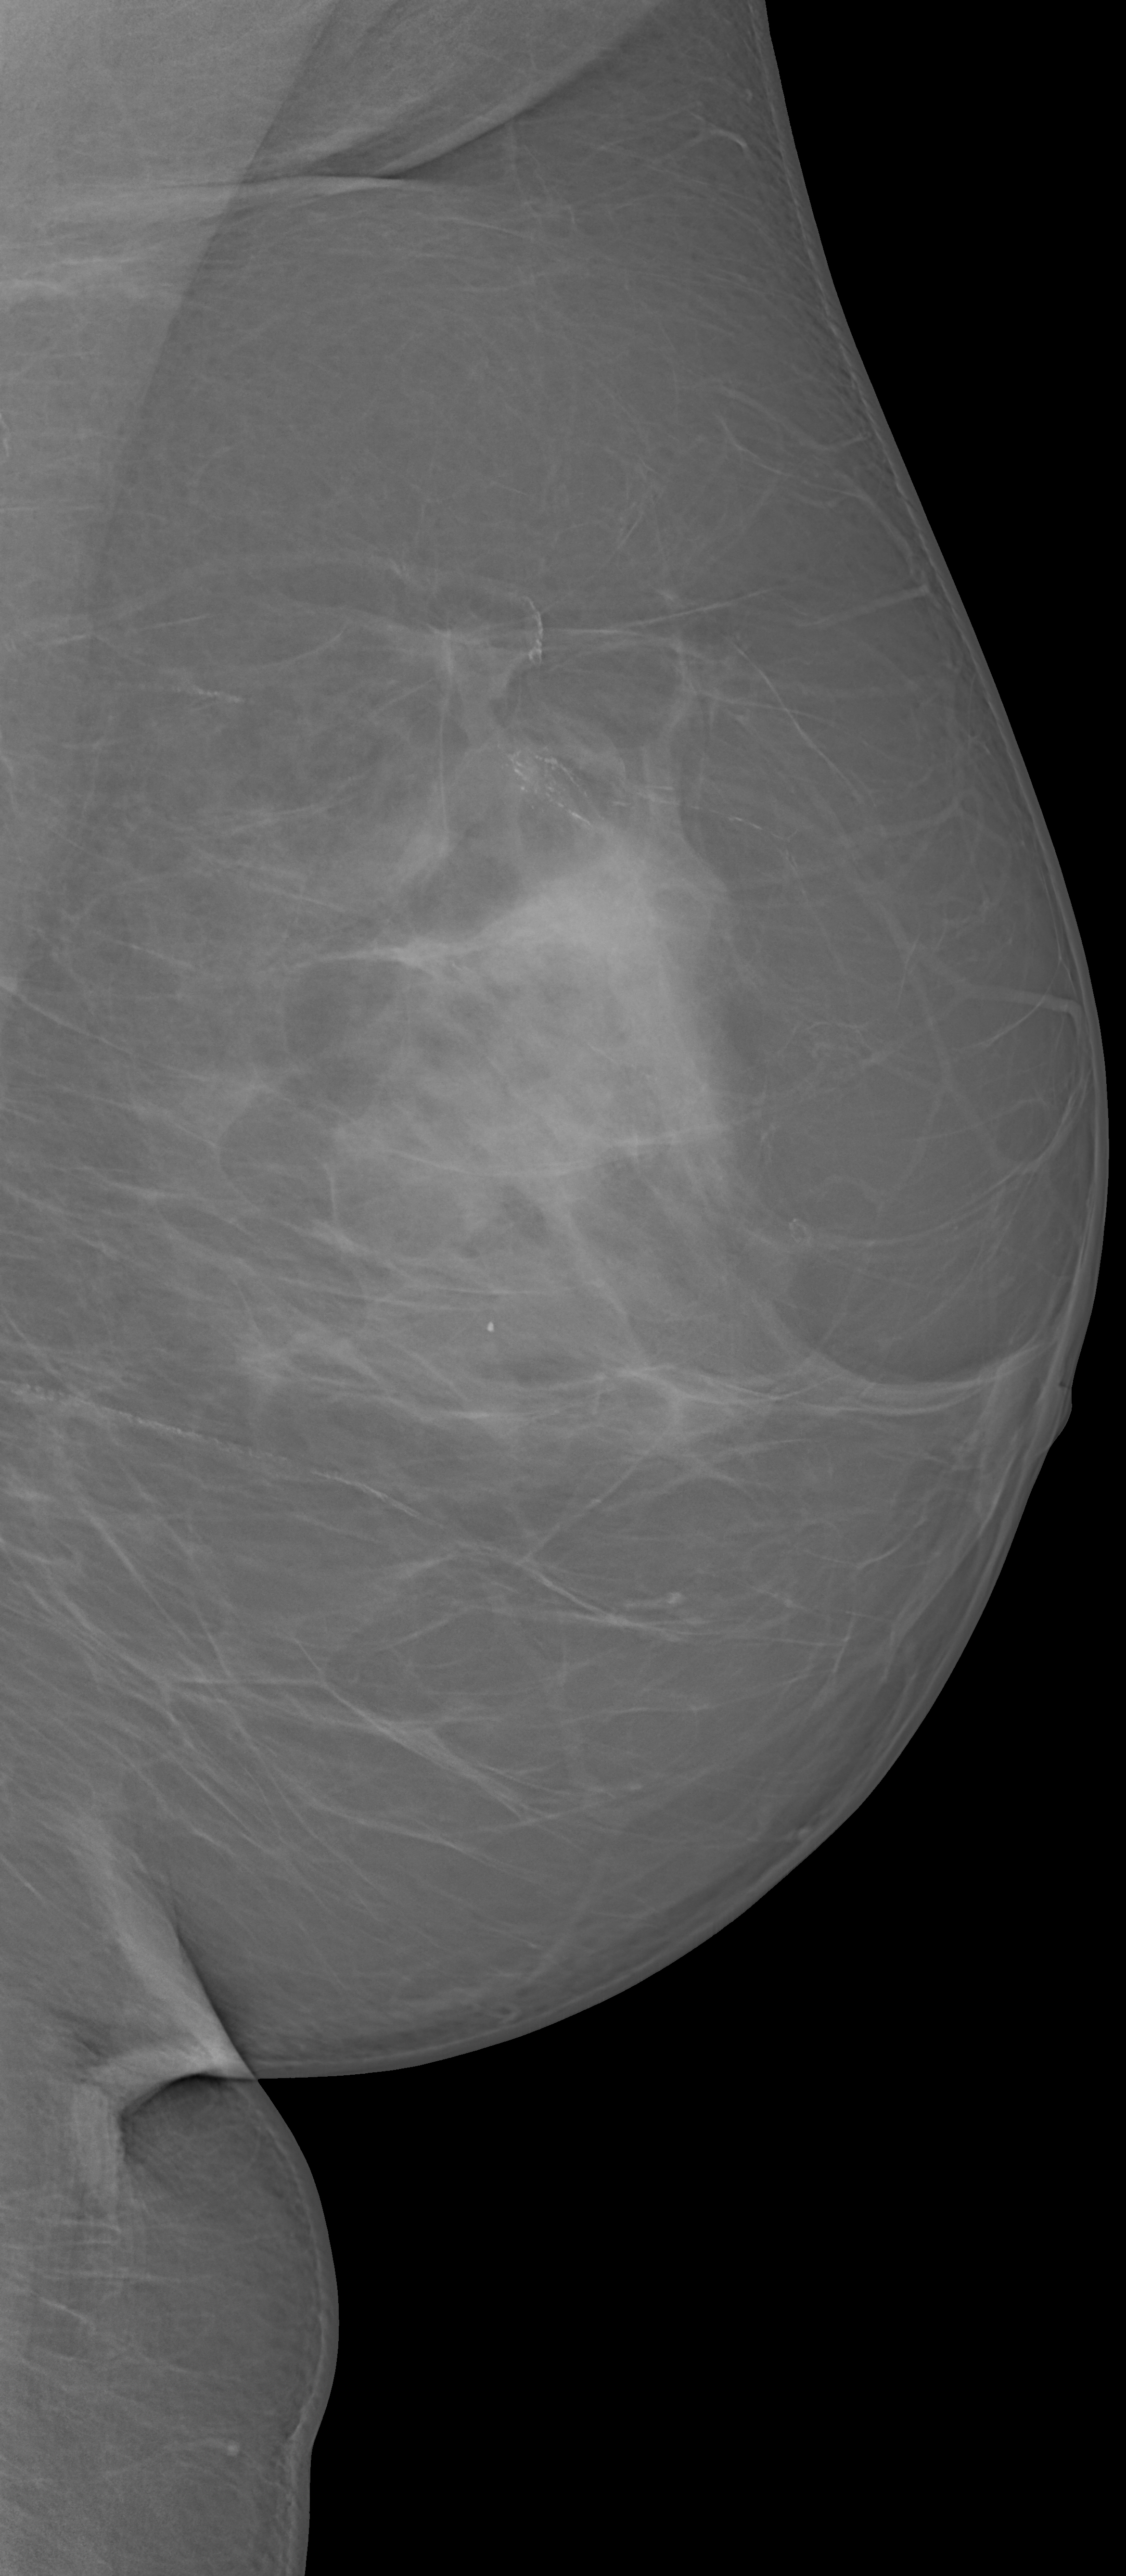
Left MLO mammogram.
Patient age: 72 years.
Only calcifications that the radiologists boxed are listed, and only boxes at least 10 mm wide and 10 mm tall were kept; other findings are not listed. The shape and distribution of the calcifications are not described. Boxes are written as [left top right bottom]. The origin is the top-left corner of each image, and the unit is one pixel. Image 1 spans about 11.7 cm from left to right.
Marked in image 1: calcifications, at [462 730 808 902].
The box measures about 36 x 18 mm (width x height).
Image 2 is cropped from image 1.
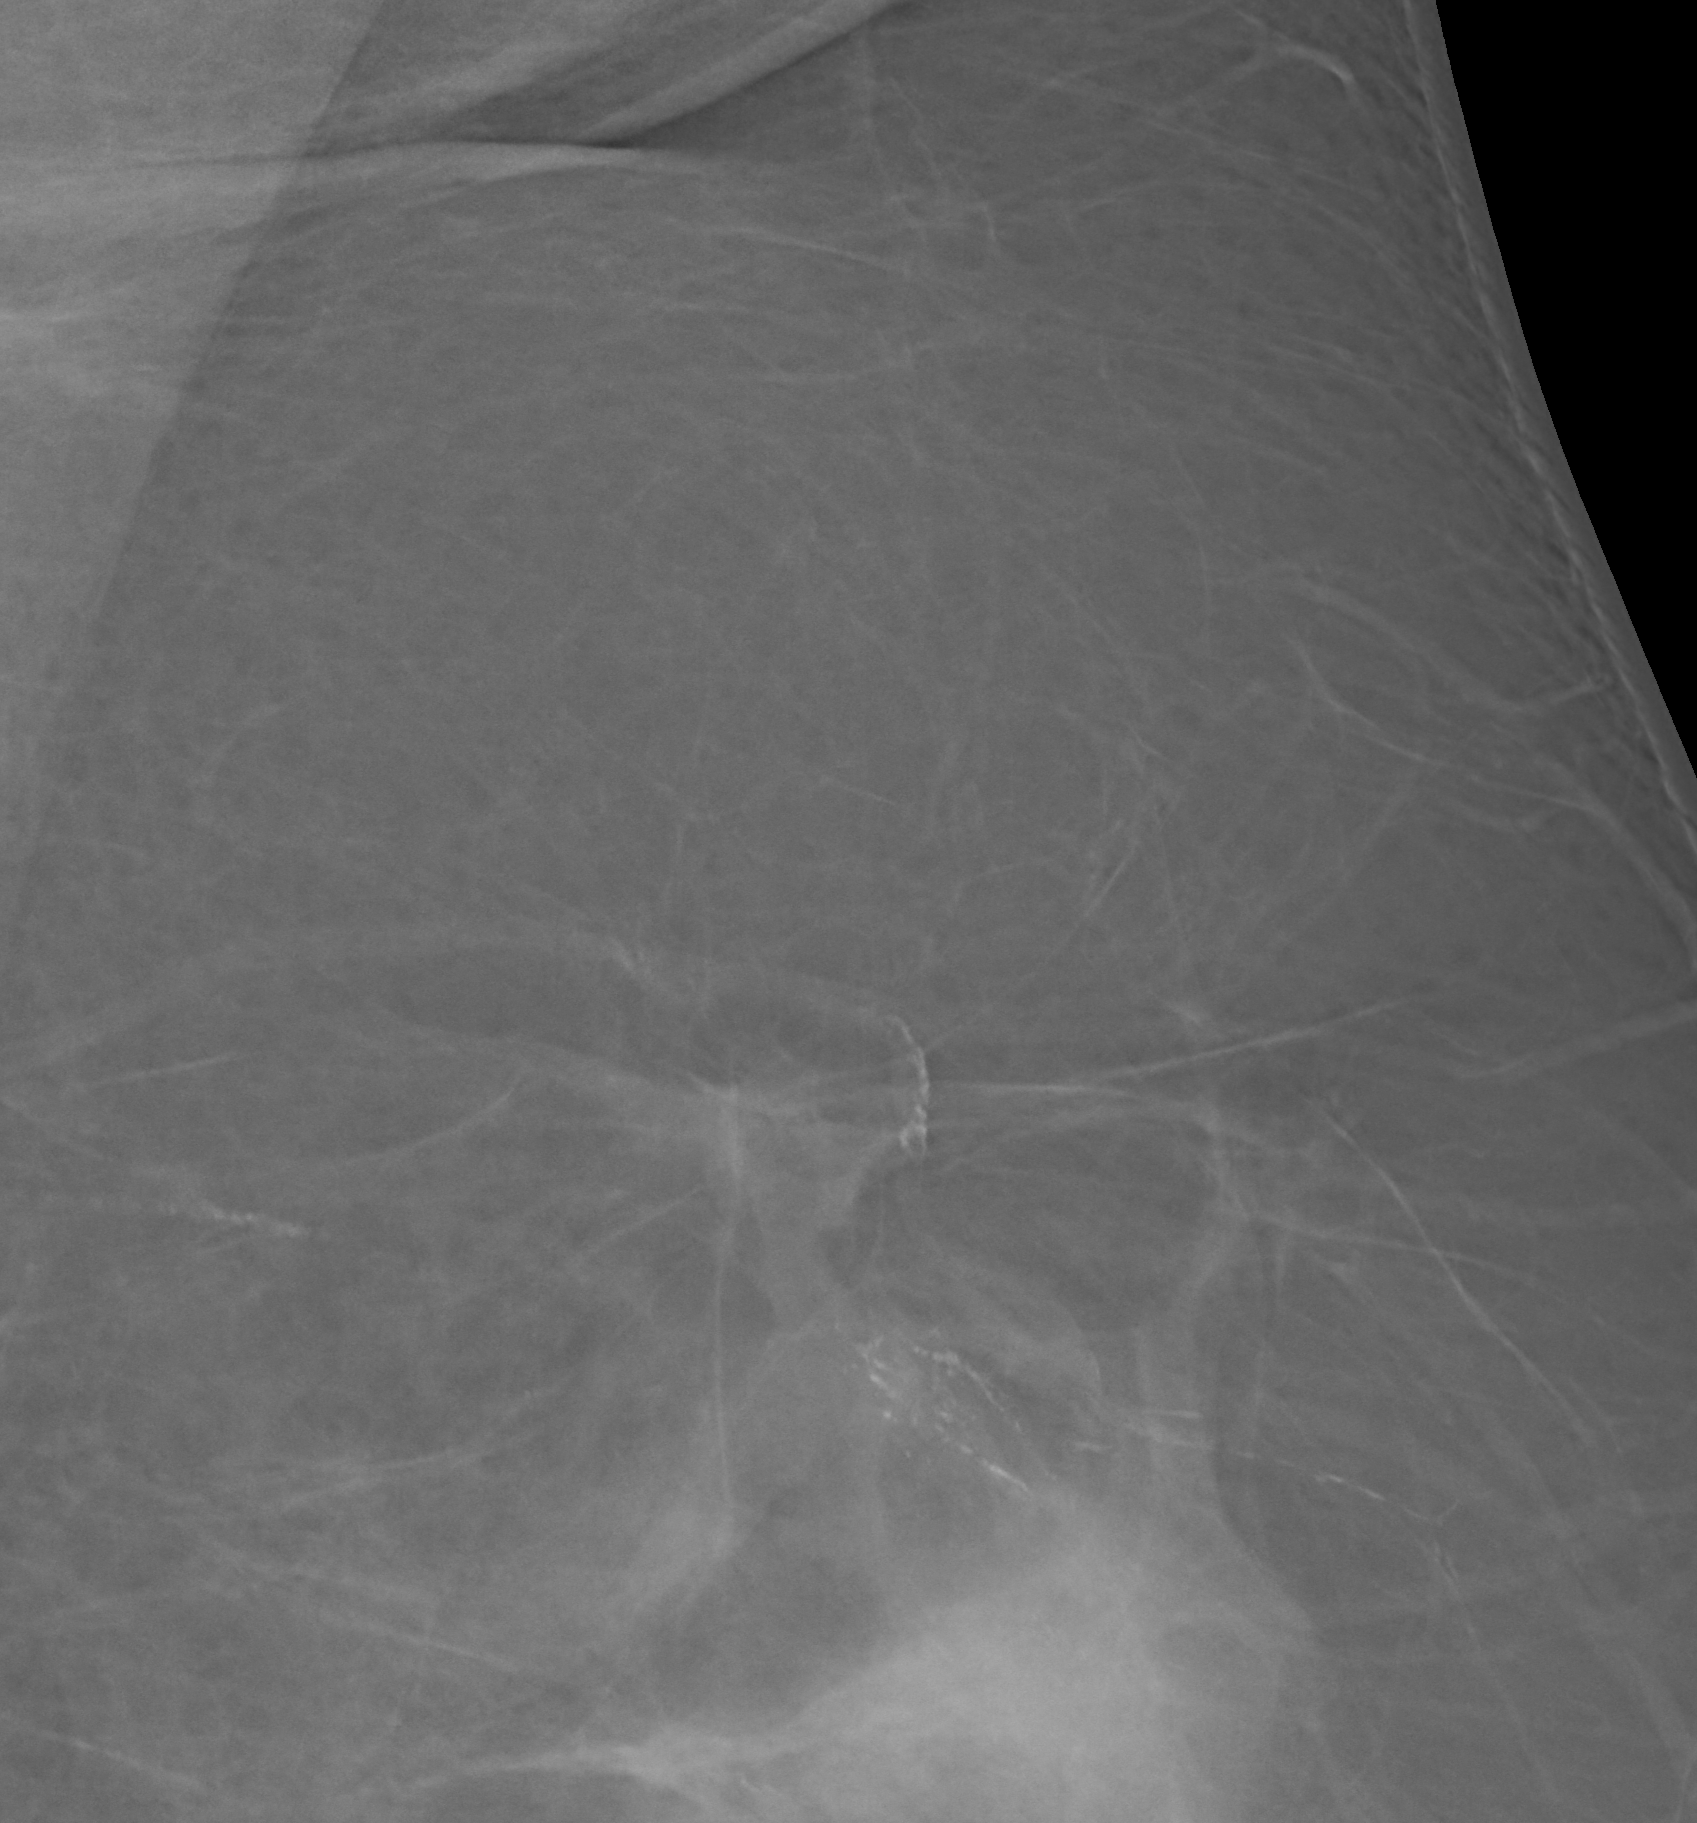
Within this crop (image 2) the box around the marked calcifications lies at [761 1293 1481 1651].